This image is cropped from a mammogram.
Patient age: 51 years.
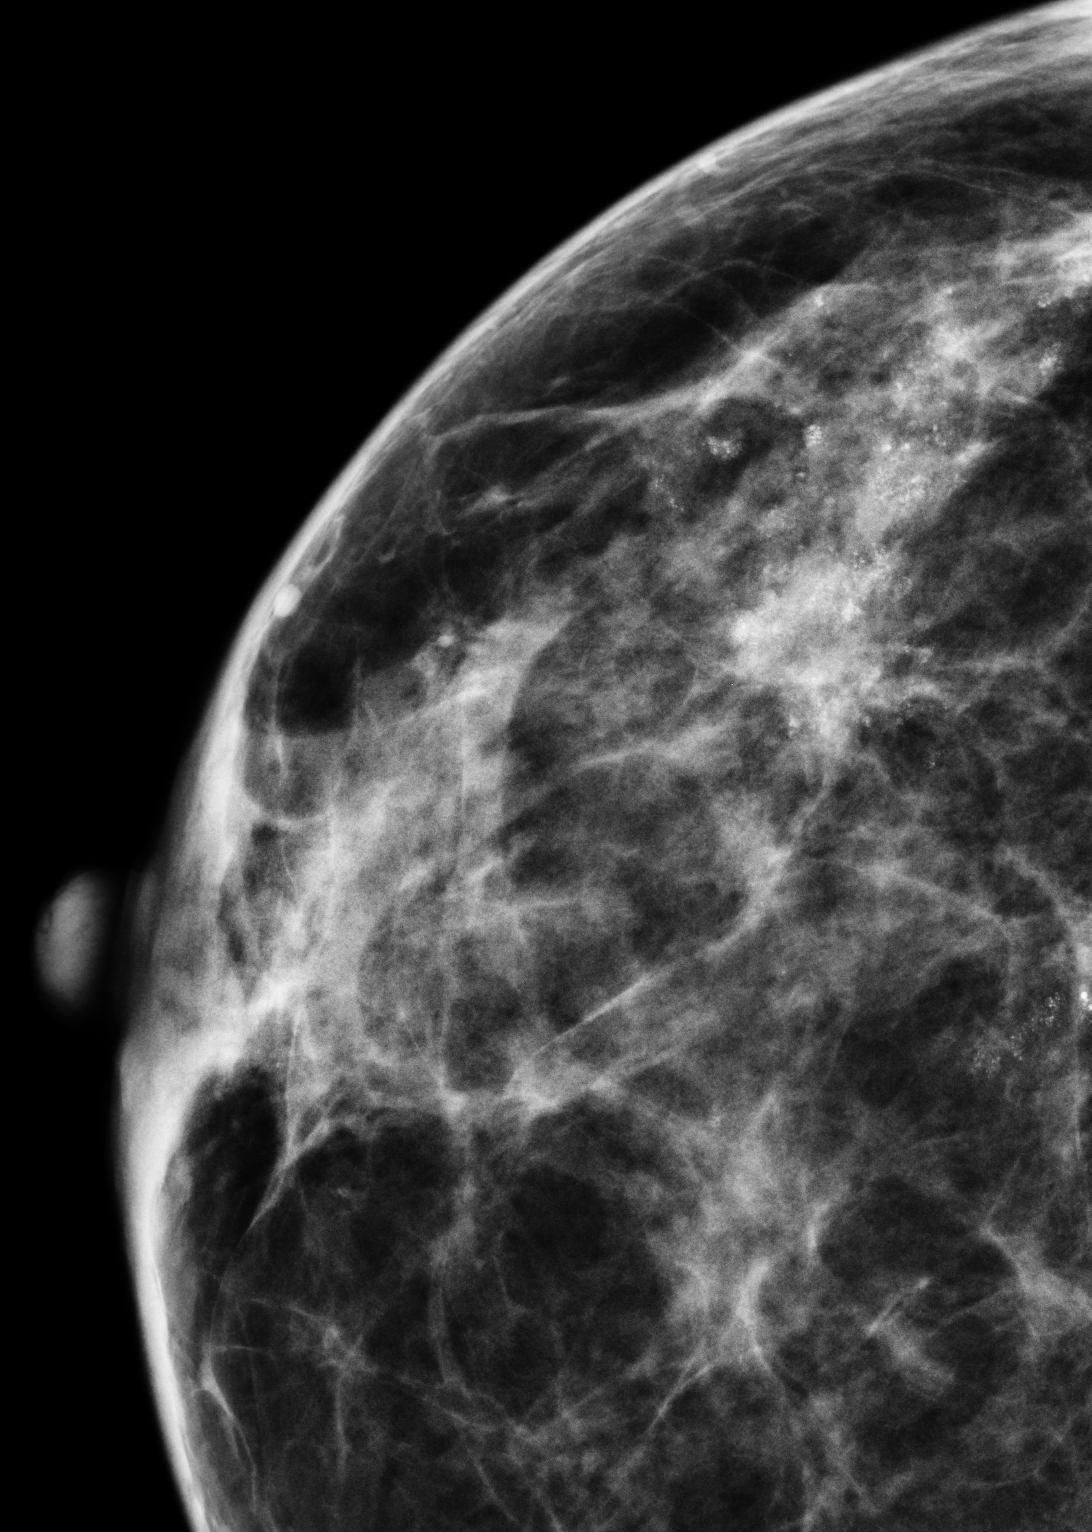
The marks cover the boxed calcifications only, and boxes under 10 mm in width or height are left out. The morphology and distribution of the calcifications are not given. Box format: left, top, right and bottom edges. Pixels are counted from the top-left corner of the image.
The radiologists marked microcalcifications: {"left": 672, "top": 232, "right": 1069, "bottom": 840} and {"left": 945, "top": 959, "right": 1092, "bottom": 1124}.